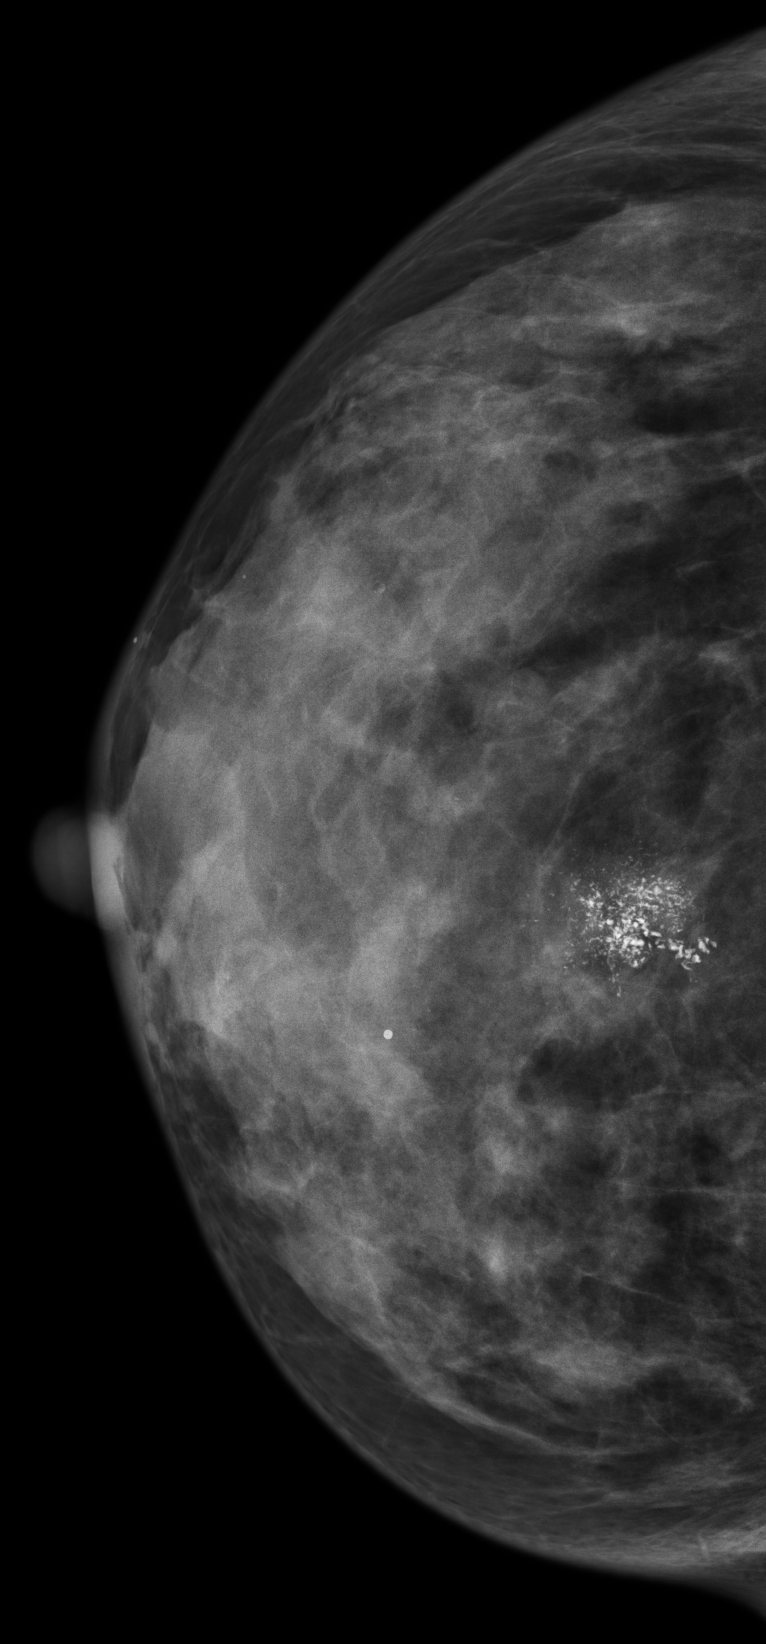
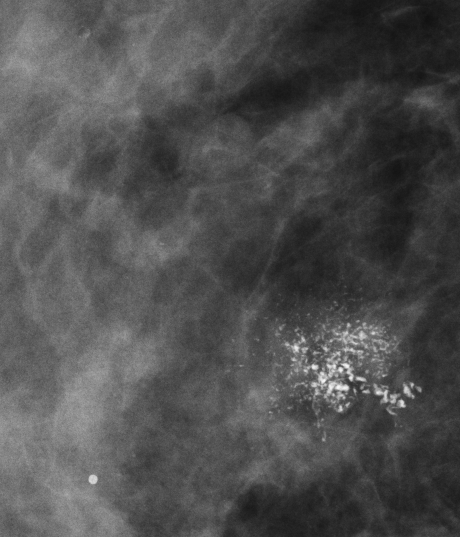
This is the craniocaudal (CC) view of the right breast.
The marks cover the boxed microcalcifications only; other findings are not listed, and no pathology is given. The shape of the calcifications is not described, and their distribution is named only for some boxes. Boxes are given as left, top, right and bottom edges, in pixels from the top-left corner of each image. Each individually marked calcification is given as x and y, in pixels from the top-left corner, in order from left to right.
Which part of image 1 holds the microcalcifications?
The radiologists marked a cluster of microcalcifications in image 1: {"left": 516, "top": 830, "right": 724, "bottom": 1011}.
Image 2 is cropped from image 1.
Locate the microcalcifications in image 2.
The marked calcifications lie within {"left": 221, "top": 275, "right": 429, "bottom": 456} in image 2.
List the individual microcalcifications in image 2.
The radiologists marked 115 calcifications individually in image 2, at {"x": 228, "y": 370}, {"x": 233, "y": 340}, {"x": 241, "y": 365}, {"x": 254, "y": 354}, {"x": 257, "y": 339}, {"x": 265, "y": 318}, {"x": 267, "y": 352}, {"x": 270, "y": 412}, {"x": 271, "y": 398}, {"x": 276, "y": 319}, {"x": 276, "y": 364}, {"x": 276, "y": 389}, {"x": 277, "y": 304}, {"x": 277, "y": 334}, {"x": 279, "y": 294}, {"x": 279, "y": 411}, {"x": 280, "y": 328}, {"x": 281, "y": 372}, {"x": 286, "y": 344}, {"x": 289, "y": 407}, {"x": 291, "y": 373}, {"x": 293, "y": 359}, {"x": 295, "y": 304}, {"x": 295, "y": 385}, {"x": 296, "y": 329}, {"x": 296, "y": 348}, {"x": 296, "y": 370}, {"x": 299, "y": 362}, {"x": 300, "y": 400}, {"x": 303, "y": 339}, {"x": 303, "y": 383}, {"x": 305, "y": 349}, {"x": 305, "y": 370}, {"x": 307, "y": 408}, {"x": 308, "y": 314}, {"x": 309, "y": 296}, {"x": 309, "y": 398}, {"x": 310, "y": 289}, {"x": 314, "y": 298}, {"x": 314, "y": 367}, {"x": 314, "y": 384}, {"x": 315, "y": 352}, {"x": 316, "y": 393}, {"x": 317, "y": 338}, {"x": 322, "y": 336}, {"x": 322, "y": 374}, {"x": 322, "y": 419}, {"x": 323, "y": 326}, {"x": 323, "y": 380}, {"x": 323, "y": 439}, {"x": 325, "y": 348}, {"x": 328, "y": 359}, {"x": 330, "y": 374}, {"x": 330, "y": 387}, {"x": 331, "y": 308}, {"x": 331, "y": 340}, {"x": 333, "y": 402}, {"x": 334, "y": 366}, {"x": 335, "y": 302}, {"x": 336, "y": 333}, {"x": 338, "y": 353}, {"x": 338, "y": 387}, {"x": 338, "y": 397}, {"x": 339, "y": 326}, {"x": 340, "y": 369}, {"x": 340, "y": 409}, {"x": 342, "y": 277}, {"x": 345, "y": 286}, {"x": 345, "y": 349}, {"x": 345, "y": 358}, {"x": 345, "y": 387}, {"x": 346, "y": 333}, {"x": 346, "y": 365}, {"x": 348, "y": 324}, {"x": 348, "y": 404}, {"x": 351, "y": 350}, {"x": 351, "y": 377}, {"x": 352, "y": 397}, {"x": 353, "y": 299}, {"x": 353, "y": 336}, {"x": 355, "y": 391}, {"x": 357, "y": 321}, {"x": 359, "y": 351}, {"x": 360, "y": 289}, {"x": 360, "y": 364}, {"x": 361, "y": 298}, {"x": 361, "y": 335}, {"x": 361, "y": 379}, {"x": 362, "y": 387}, {"x": 364, "y": 324}, {"x": 365, "y": 391}, {"x": 366, "y": 346}, {"x": 367, "y": 370}, {"x": 373, "y": 333}, {"x": 373, "y": 359}, {"x": 377, "y": 392}, {"x": 379, "y": 341}, {"x": 383, "y": 375}, {"x": 384, "y": 349}, {"x": 385, "y": 392}, {"x": 385, "y": 399}, {"x": 387, "y": 344}, {"x": 387, "y": 352}, {"x": 389, "y": 324}, {"x": 390, "y": 364}, {"x": 390, "y": 412}, {"x": 393, "y": 400}, {"x": 395, "y": 337}, {"x": 395, "y": 347}, {"x": 395, "y": 424}, {"x": 401, "y": 426}, {"x": 402, "y": 404}, {"x": 406, "y": 389}, {"x": 412, "y": 384}, {"x": 420, "y": 389}.